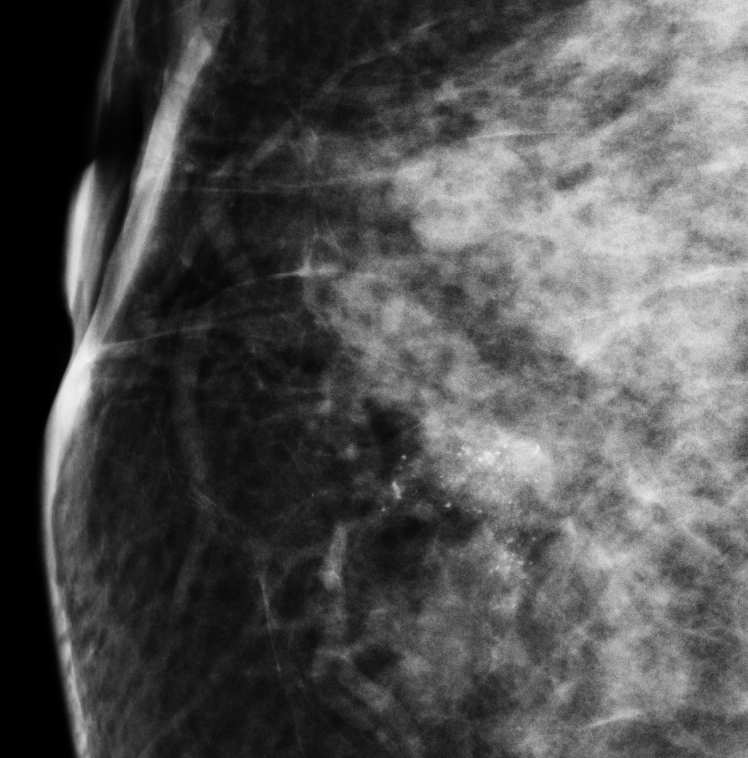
This image is cropped from a mammogram.
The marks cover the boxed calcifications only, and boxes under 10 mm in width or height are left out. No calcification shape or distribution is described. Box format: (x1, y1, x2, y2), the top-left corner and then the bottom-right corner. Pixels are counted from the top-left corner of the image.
The radiologists marked microcalcifications: (383, 419, 564, 612).